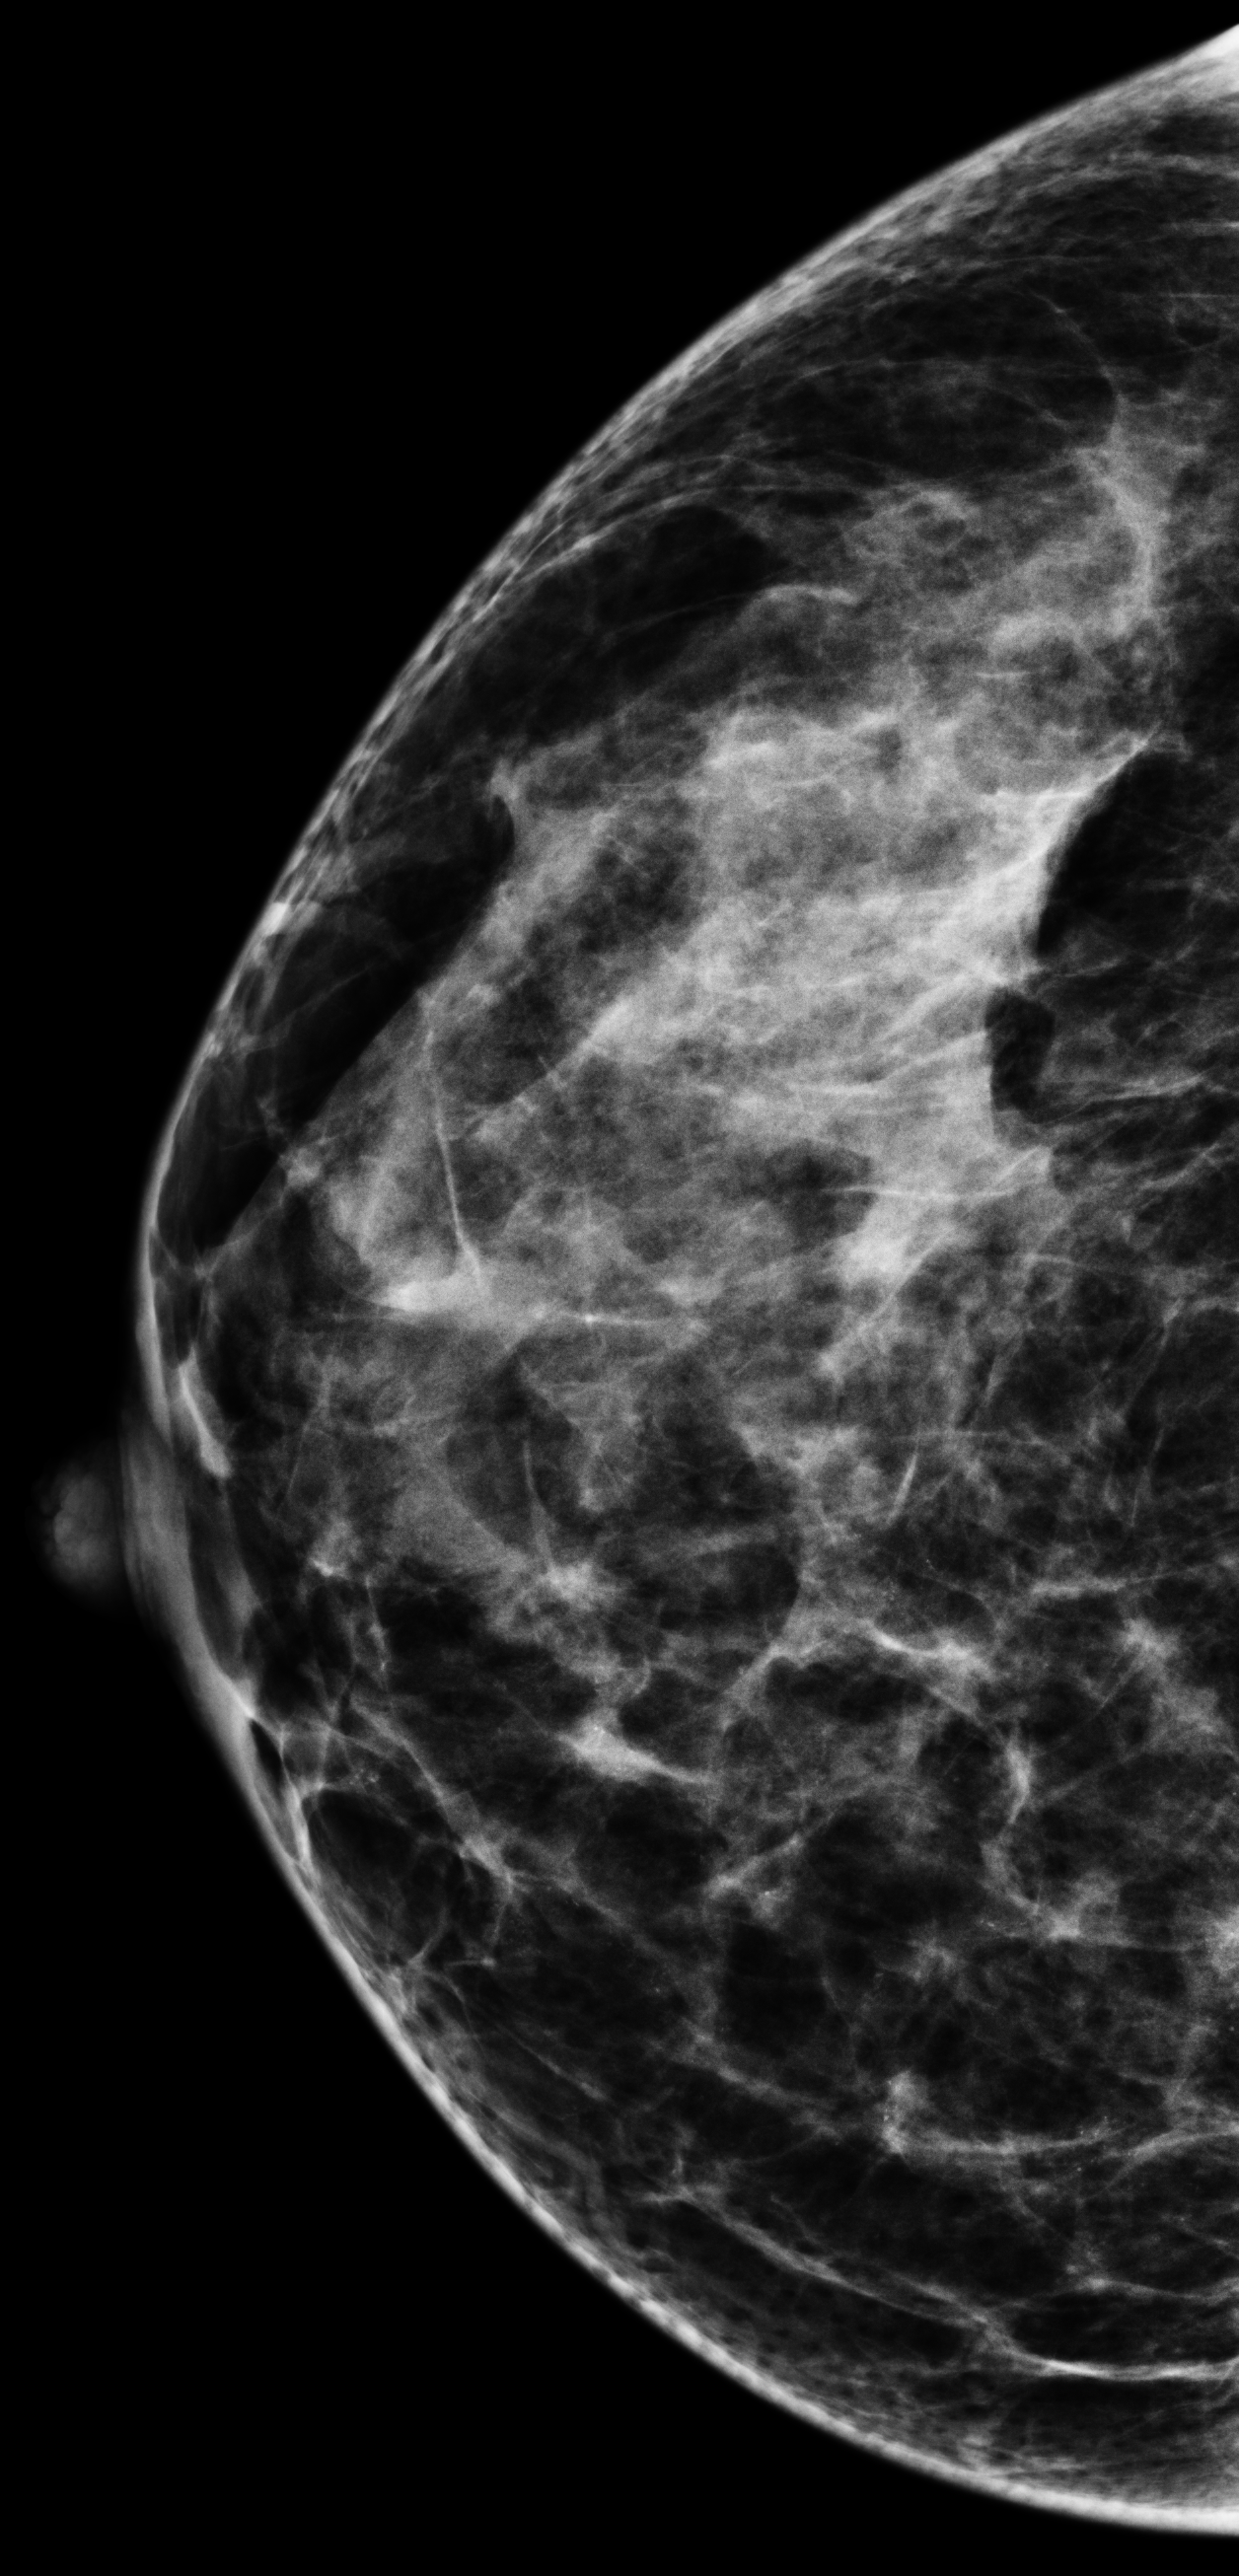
Mammogram of the right breast, craniocaudal (CC) view.
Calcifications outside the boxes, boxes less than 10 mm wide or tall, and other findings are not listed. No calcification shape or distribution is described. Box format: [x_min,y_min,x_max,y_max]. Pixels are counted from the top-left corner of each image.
The radiologists marked microcalcifications in image 1: [318,1607,1128,2334].
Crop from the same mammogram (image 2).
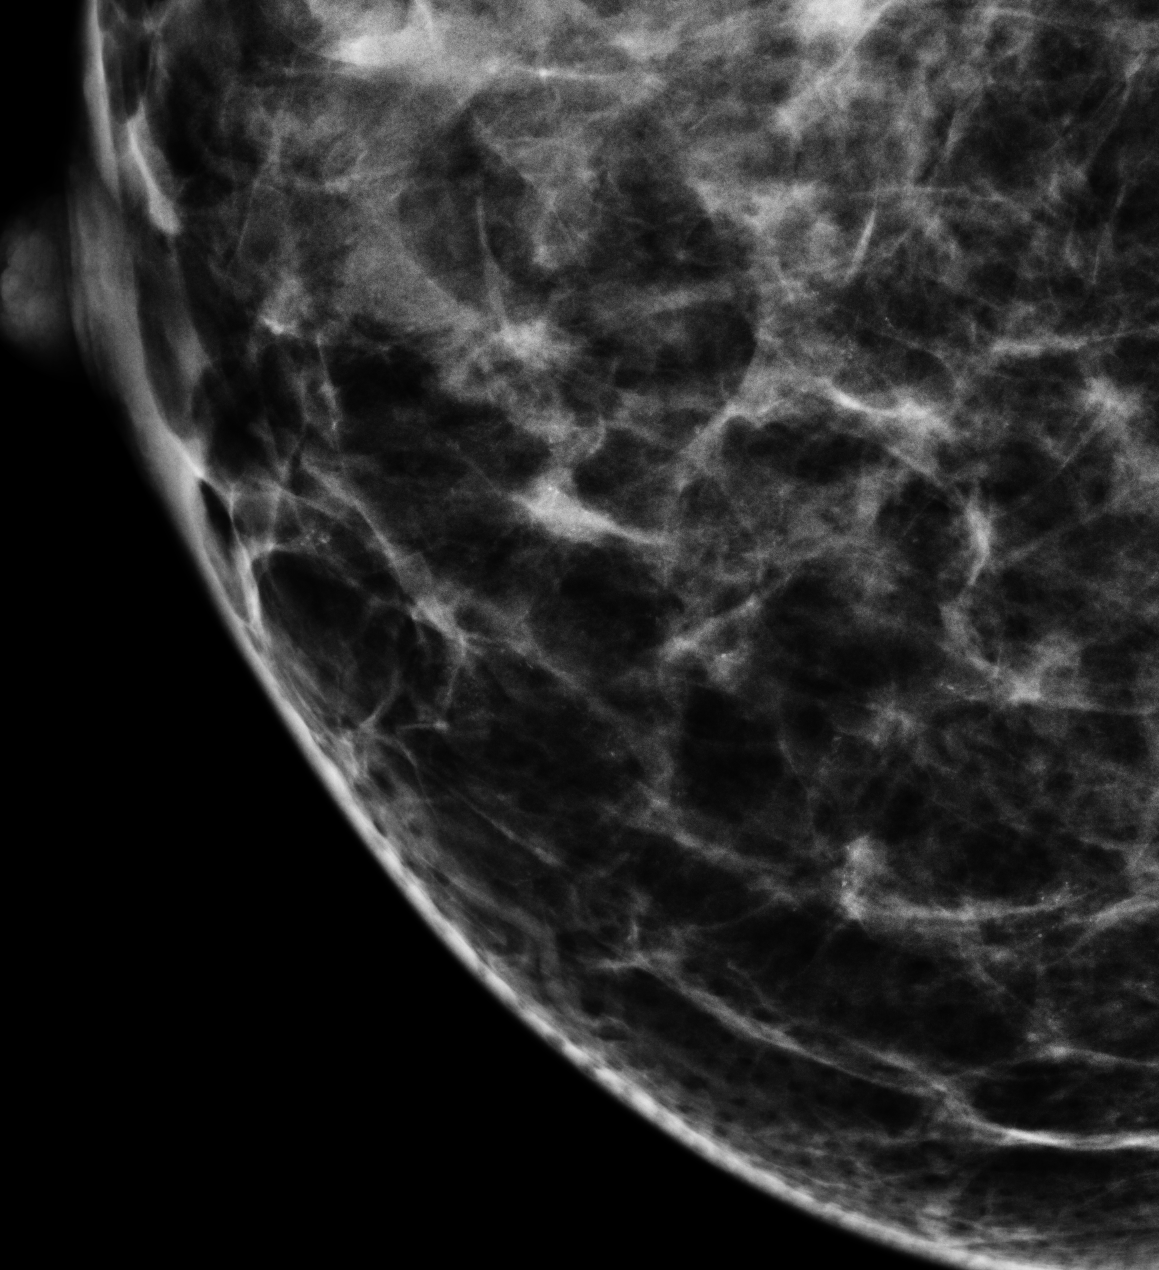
In image 2, the box around the marked calcifications lies at [268,365,1089,1103].